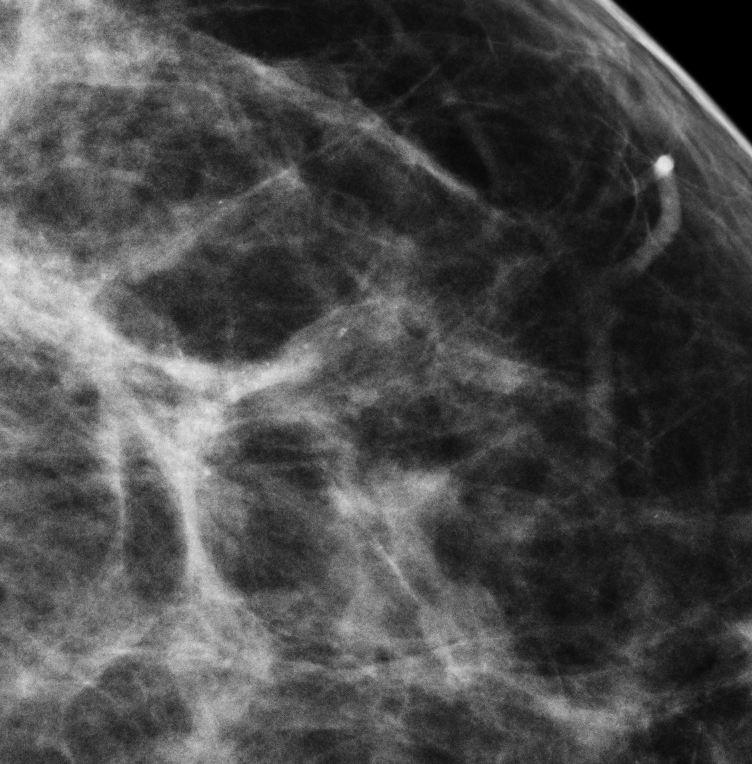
Cropped detail of a digital mammogram.
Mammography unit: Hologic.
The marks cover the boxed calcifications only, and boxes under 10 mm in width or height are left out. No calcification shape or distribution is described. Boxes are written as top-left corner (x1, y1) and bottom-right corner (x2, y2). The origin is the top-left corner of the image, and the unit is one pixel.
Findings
The radiologists marked calcifications: (x1=174, y1=284, x2=372, y2=481).